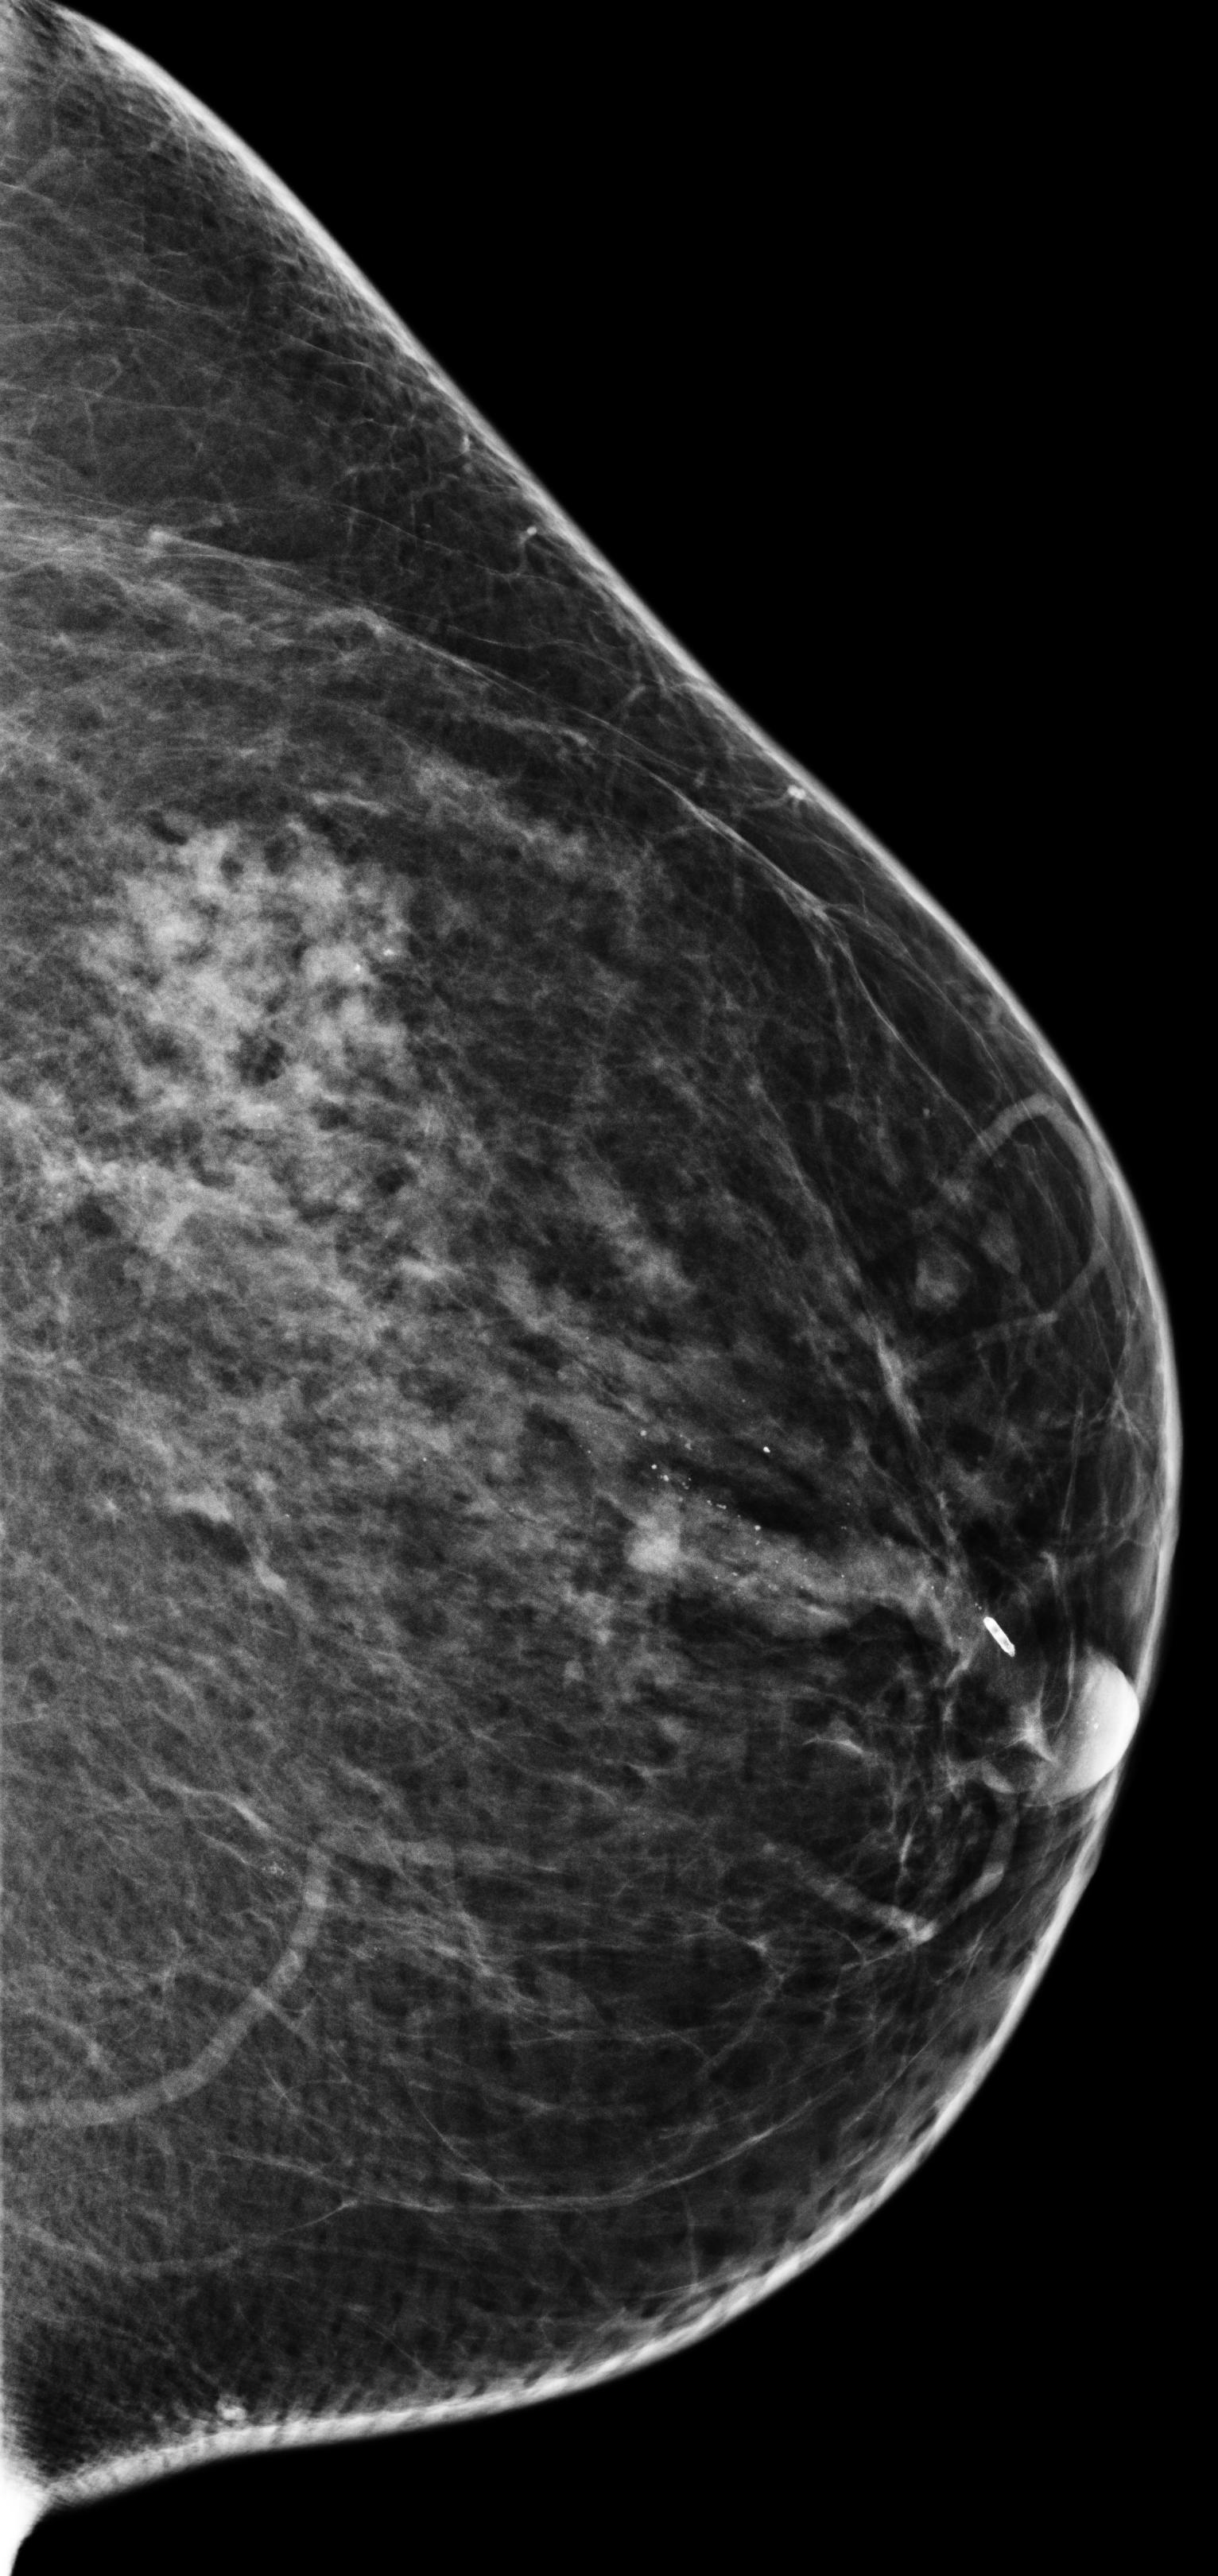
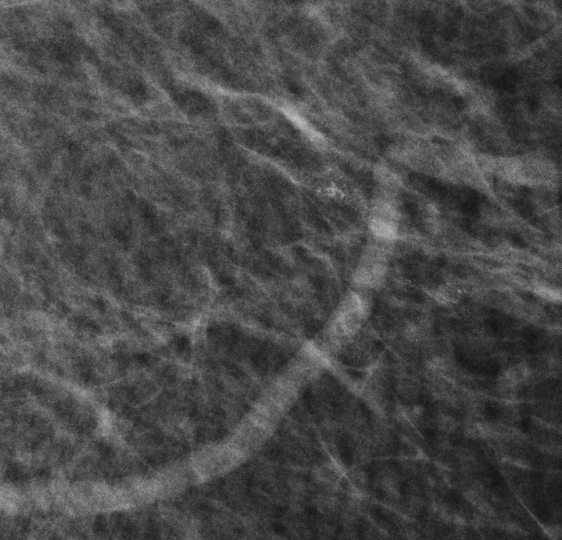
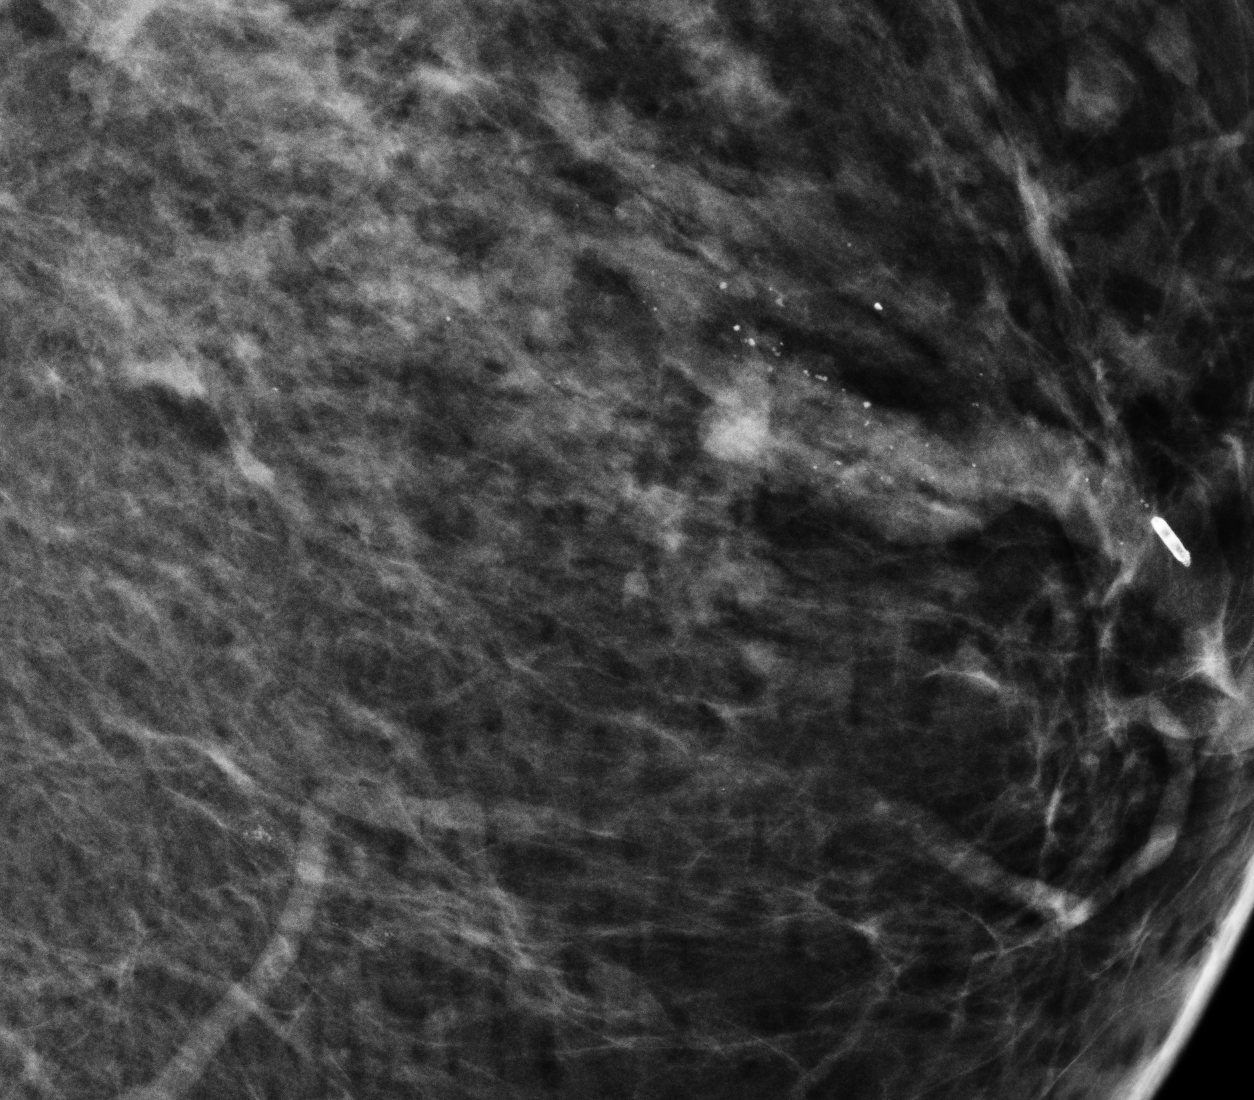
Examination: mammography. Left breast, craniocaudal (CC) view.
Acquired on a Hologic unit.
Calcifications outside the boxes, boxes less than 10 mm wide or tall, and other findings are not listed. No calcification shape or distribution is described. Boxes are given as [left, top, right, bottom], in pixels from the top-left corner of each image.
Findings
The radiologists marked calcifications in image 1: [241, 1830, 394, 1965] and [509, 1386, 981, 1657].
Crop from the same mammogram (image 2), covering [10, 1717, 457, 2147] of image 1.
The radiologists marked calcifications in image 2: [290, 142, 483, 311].
Image 2 contains the first of the boxes listed for image 1.
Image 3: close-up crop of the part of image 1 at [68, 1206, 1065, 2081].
In image 3, two boxes mark calcifications, at [217, 785, 410, 954] and [554, 226, 1148, 567].